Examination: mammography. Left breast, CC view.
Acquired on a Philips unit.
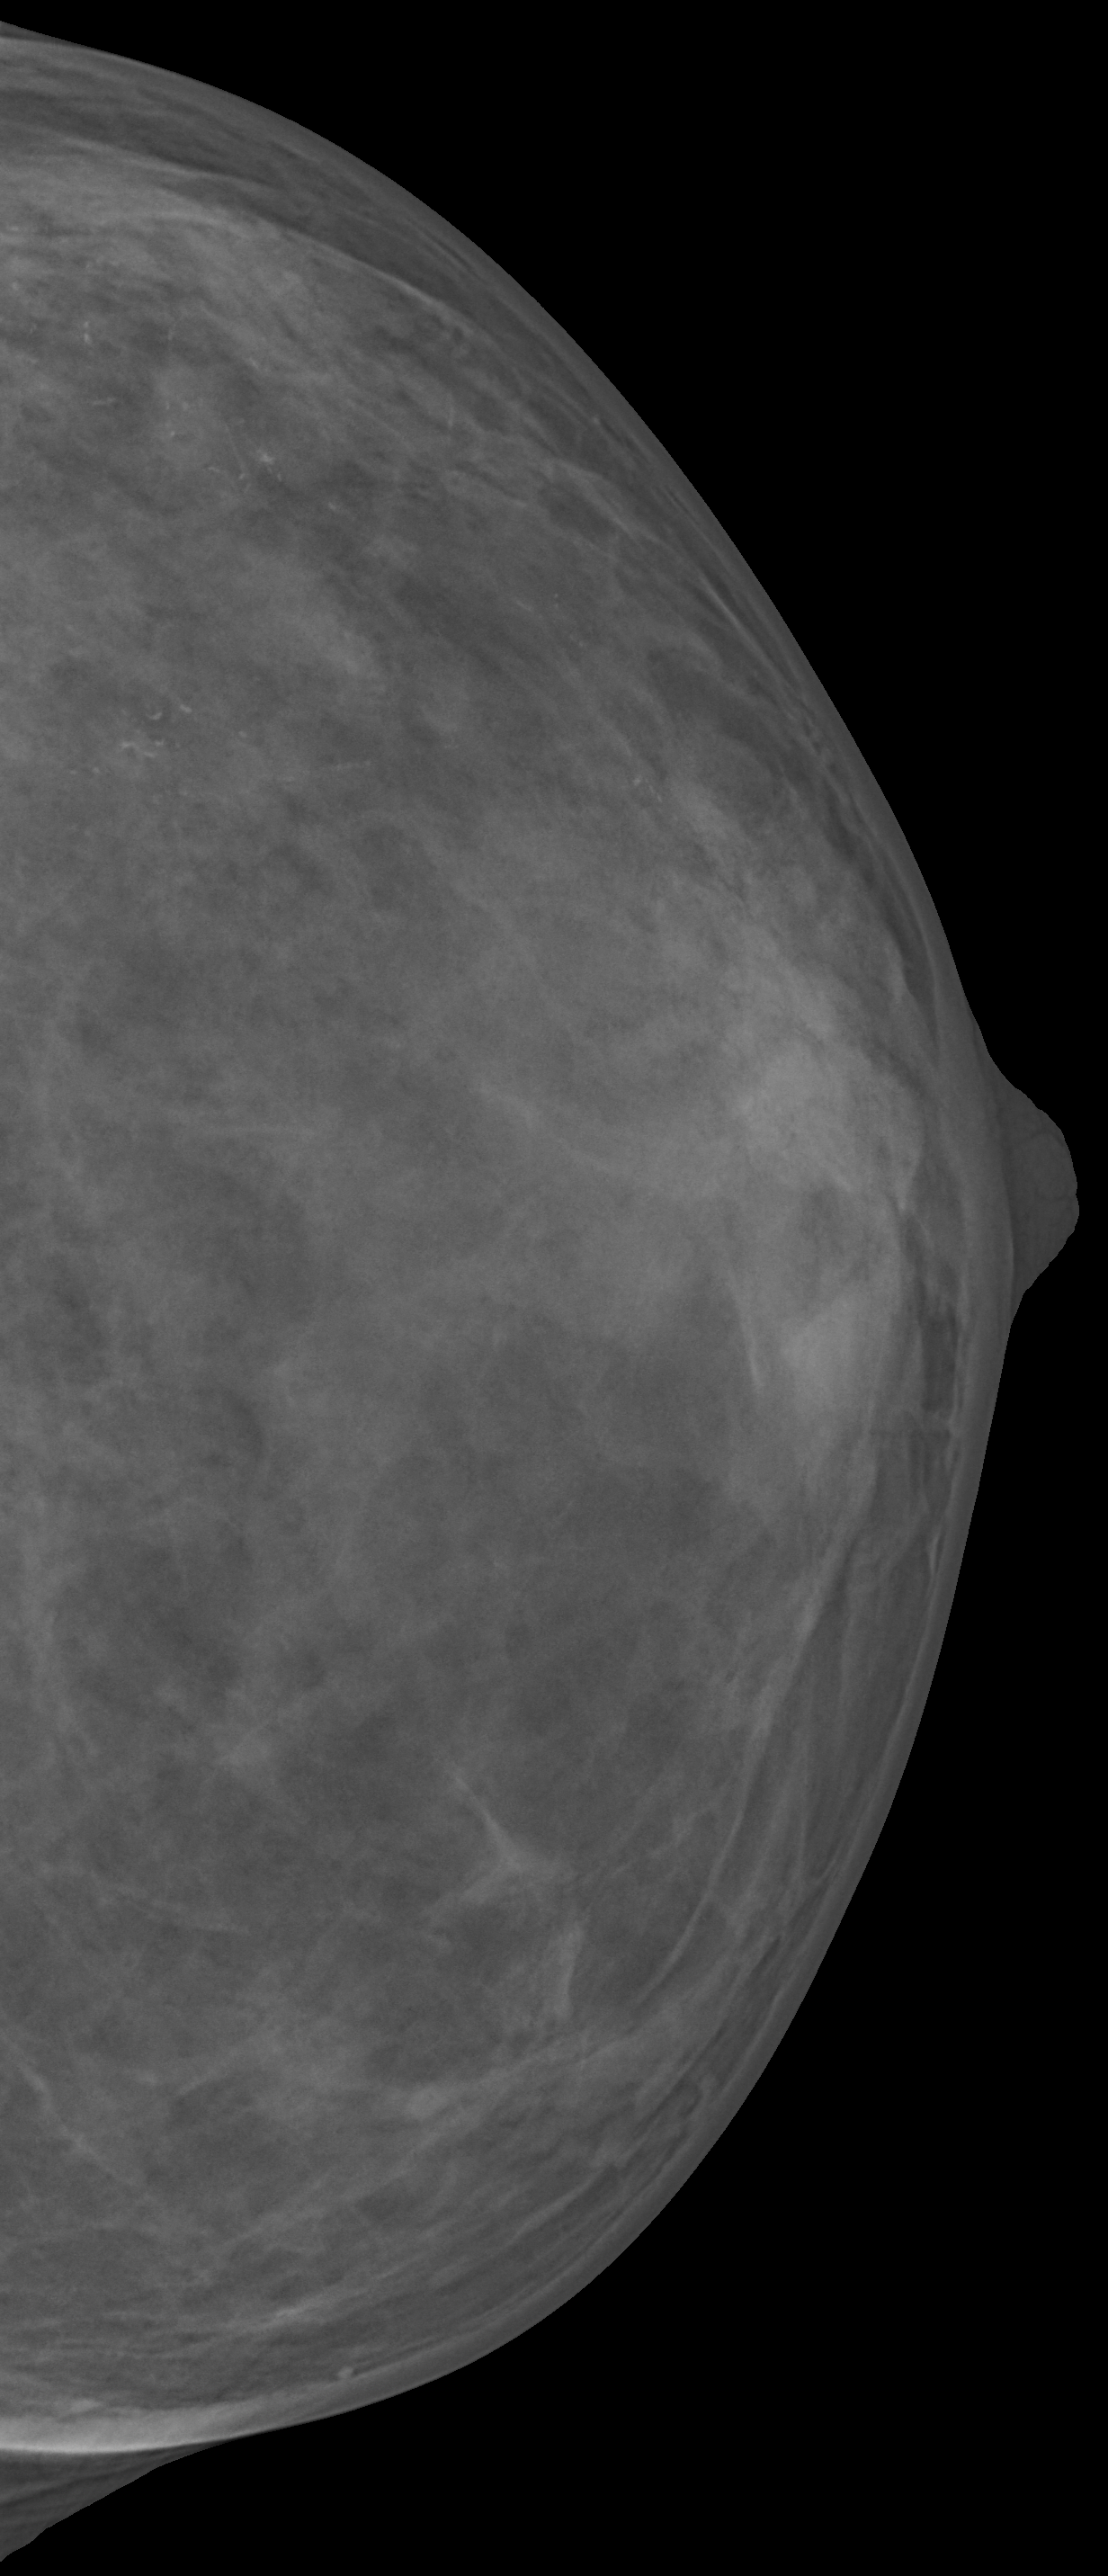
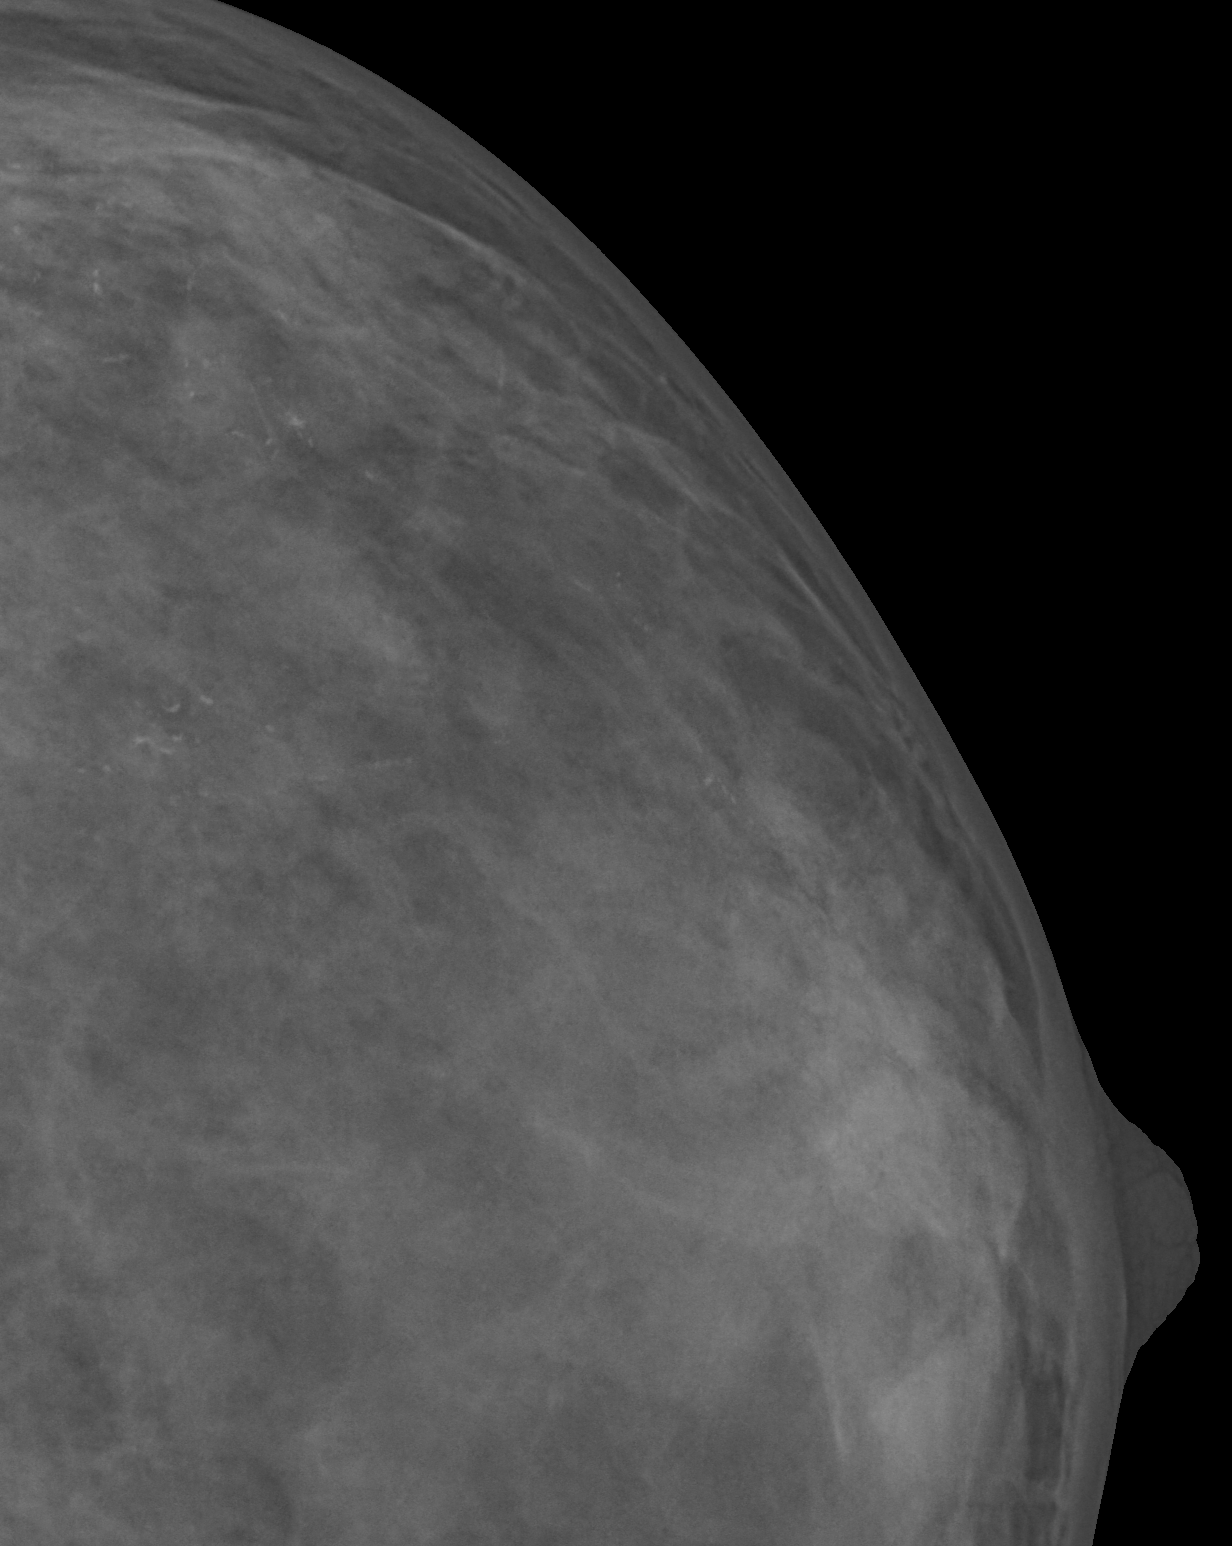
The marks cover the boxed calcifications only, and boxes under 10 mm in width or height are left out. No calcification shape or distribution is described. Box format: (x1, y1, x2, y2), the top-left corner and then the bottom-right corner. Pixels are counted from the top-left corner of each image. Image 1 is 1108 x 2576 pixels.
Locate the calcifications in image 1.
In image 1, one box marks microcalcifications, at (15, 186, 749, 902).
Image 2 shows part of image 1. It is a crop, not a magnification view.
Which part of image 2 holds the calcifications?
Within this crop (image 2) the box around the marked calcifications lies at (17, 119, 833, 915).